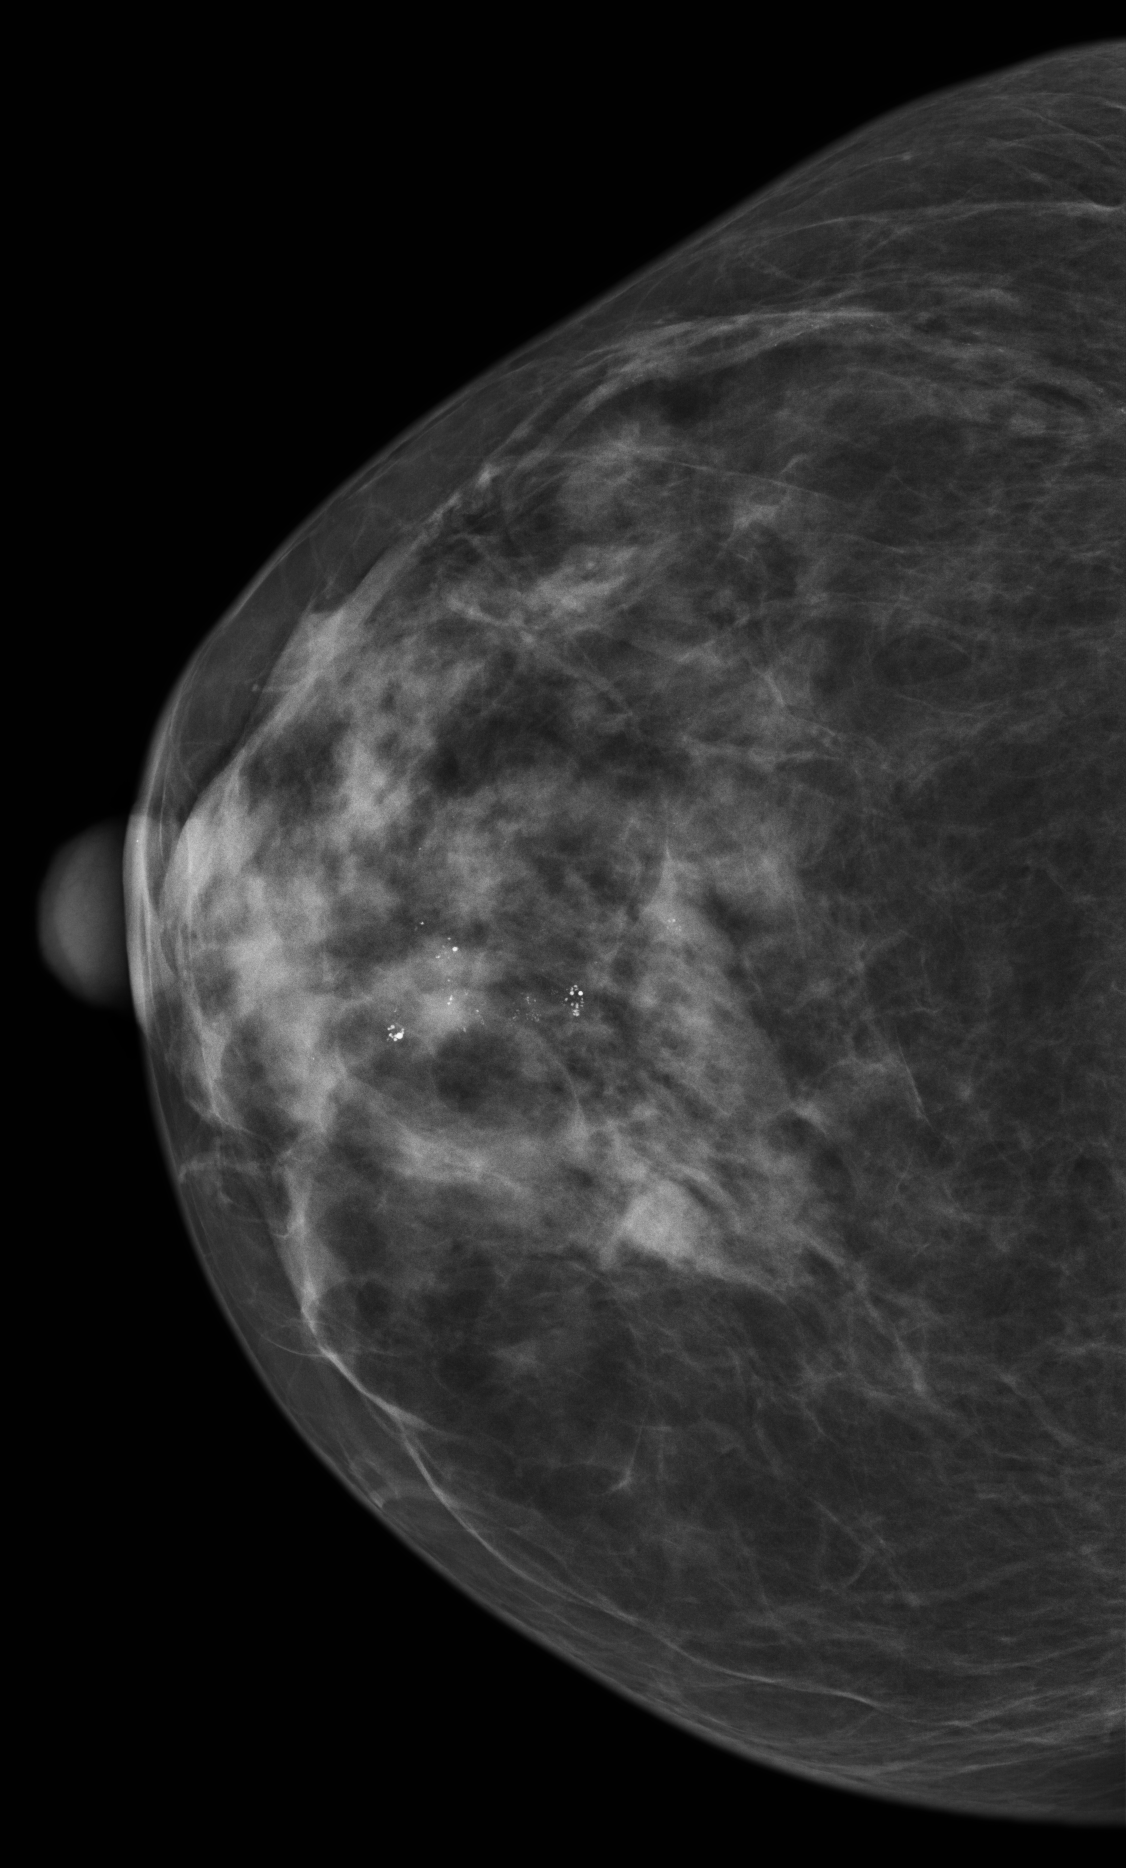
Examination: mammography. Right breast, craniocaudal view.
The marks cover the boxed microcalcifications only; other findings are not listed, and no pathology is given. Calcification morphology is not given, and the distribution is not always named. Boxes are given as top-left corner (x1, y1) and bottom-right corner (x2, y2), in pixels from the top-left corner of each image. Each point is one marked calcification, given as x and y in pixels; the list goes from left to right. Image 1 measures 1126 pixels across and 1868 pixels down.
{"image": 1, "finding": "microcalcifications", "boxes": [{"x1": 360, "y1": 898, "x2": 701, "y2": 1055}]}
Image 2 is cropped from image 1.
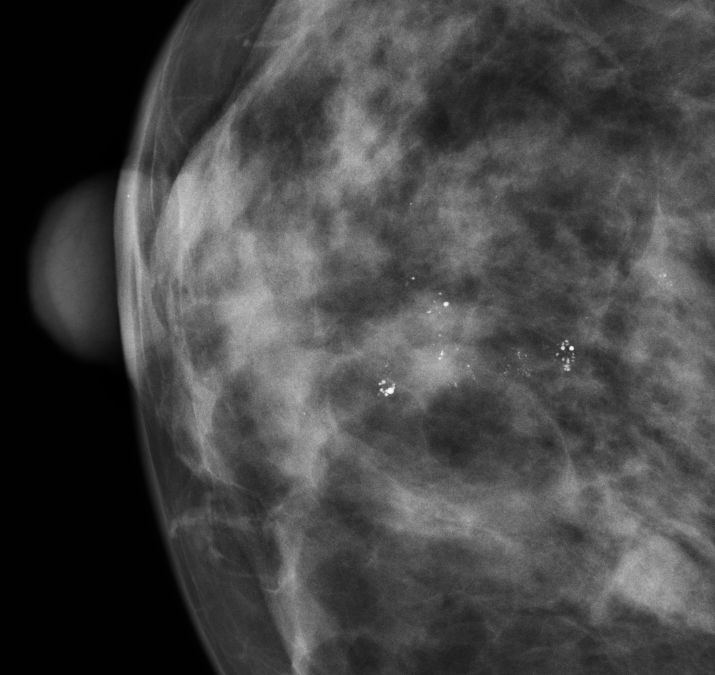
{"image": 2, "finding": "microcalcifications", "boxes": [{"x1": 351, "y1": 253, "x2": 692, "y2": 410}], "calcification_count": 34, "calcifications": [{"x": 381, "y": 390}, {"x": 383, "y": 381}, {"x": 386, "y": 365}, {"x": 390, "y": 390}, {"x": 406, "y": 284}, {"x": 413, "y": 278}, {"x": 429, "y": 311}, {"x": 434, "y": 301}, {"x": 439, "y": 335}, {"x": 439, "y": 358}, {"x": 440, "y": 293}, {"x": 441, "y": 353}, {"x": 445, "y": 304}, {"x": 455, "y": 384}, {"x": 468, "y": 365}, {"x": 505, "y": 372}, {"x": 508, "y": 365}, {"x": 518, "y": 353}, {"x": 526, "y": 355}, {"x": 528, "y": 375}, {"x": 546, "y": 346}, {"x": 557, "y": 354}, {"x": 562, "y": 348}, {"x": 563, "y": 359}, {"x": 566, "y": 340}, {"x": 567, "y": 369}, {"x": 568, "y": 360}, {"x": 571, "y": 348}, {"x": 573, "y": 356}, {"x": 573, "y": 360}, {"x": 659, "y": 283}, {"x": 660, "y": 275}, {"x": 664, "y": 275}, {"x": 670, "y": 284}]}